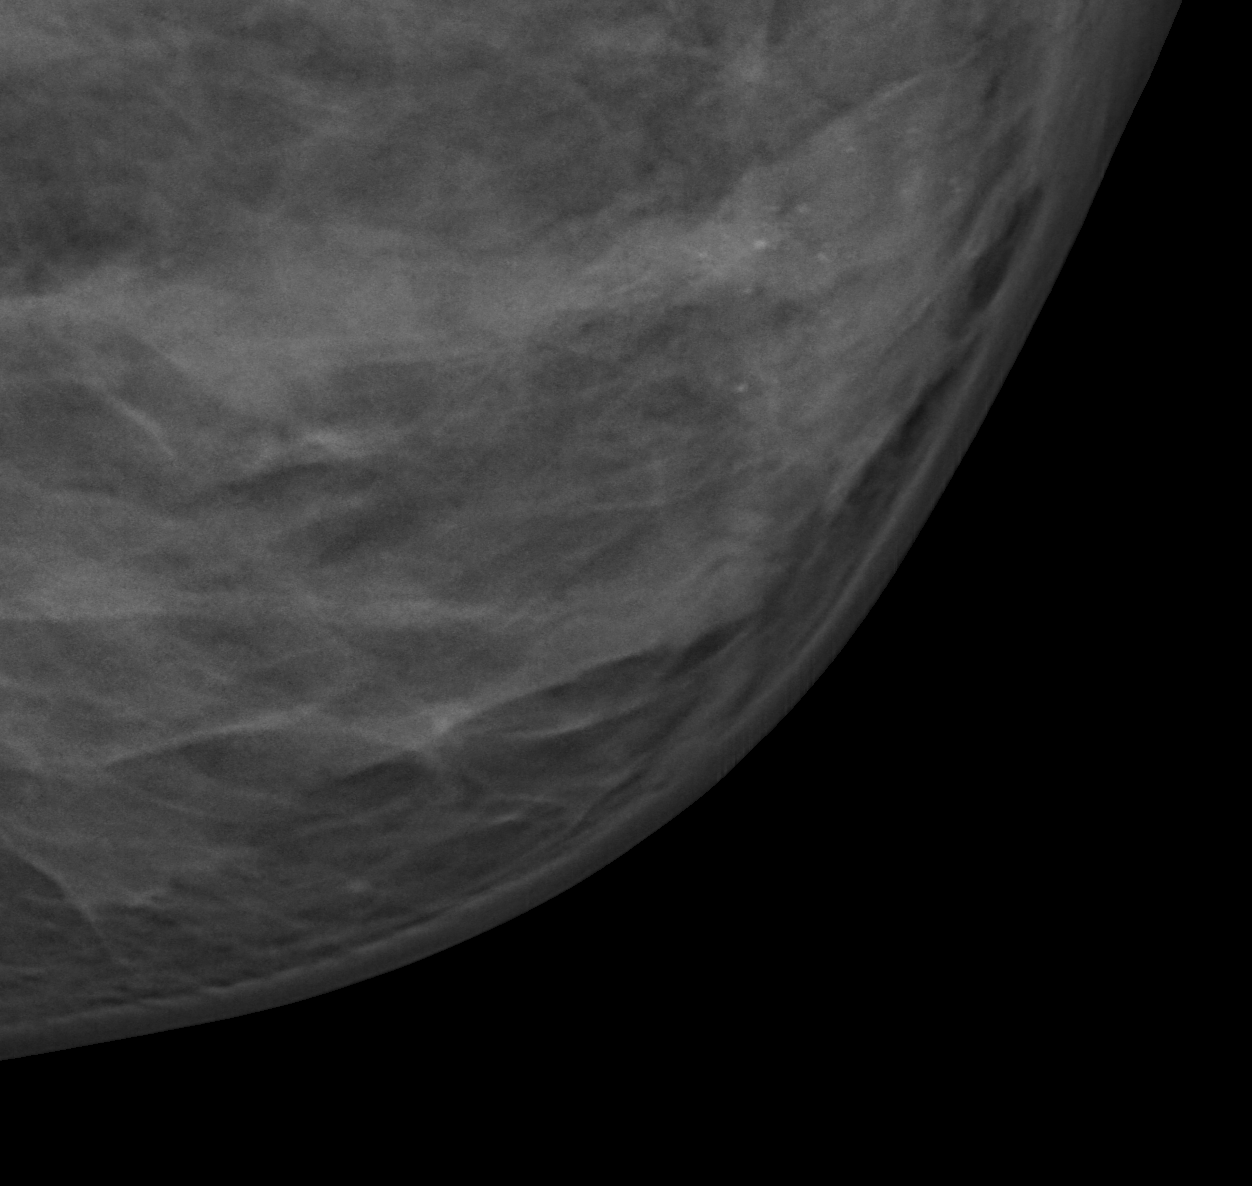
Part of a mammogram, cropped from the full view.
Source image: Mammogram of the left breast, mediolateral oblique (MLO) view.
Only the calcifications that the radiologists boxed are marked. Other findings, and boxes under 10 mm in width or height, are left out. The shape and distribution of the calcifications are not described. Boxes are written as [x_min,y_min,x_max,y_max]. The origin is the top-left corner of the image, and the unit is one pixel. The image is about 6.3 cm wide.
{"finding": "microcalcifications", "boxes": [[658,99,975,432]], "box_sizes": ["16 x 17 mm"]}